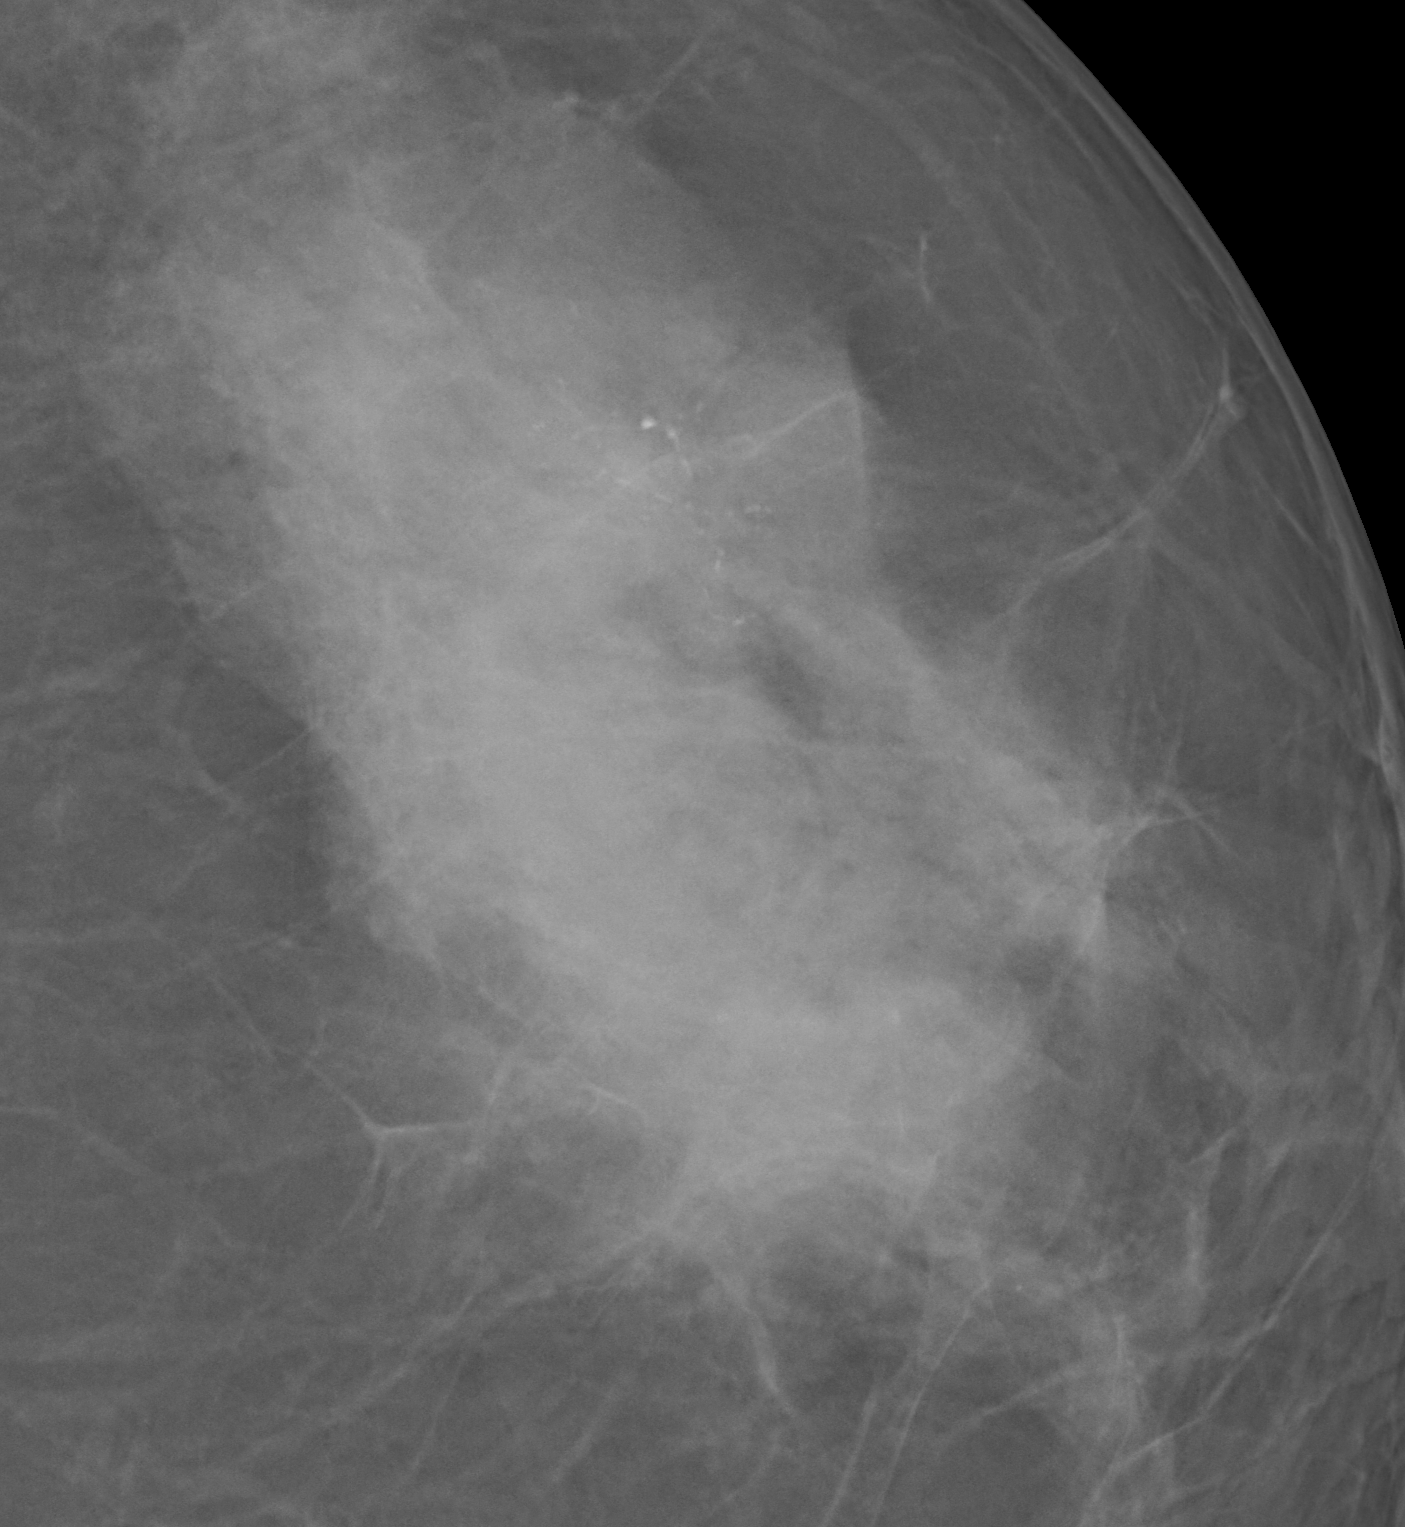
Close-up crop from a mammogram.
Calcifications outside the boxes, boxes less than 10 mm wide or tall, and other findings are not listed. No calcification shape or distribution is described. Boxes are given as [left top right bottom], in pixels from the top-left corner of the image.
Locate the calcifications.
Calcifications are marked (one box): [515 280 786 650].